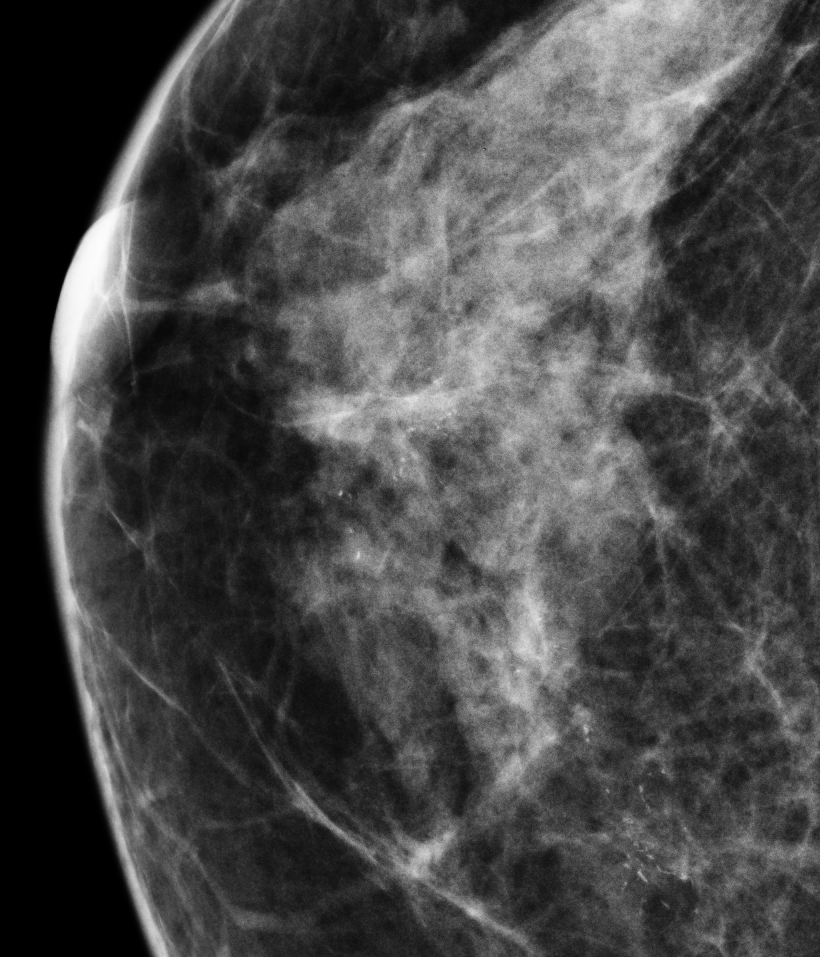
This image is cropped from a mammogram.
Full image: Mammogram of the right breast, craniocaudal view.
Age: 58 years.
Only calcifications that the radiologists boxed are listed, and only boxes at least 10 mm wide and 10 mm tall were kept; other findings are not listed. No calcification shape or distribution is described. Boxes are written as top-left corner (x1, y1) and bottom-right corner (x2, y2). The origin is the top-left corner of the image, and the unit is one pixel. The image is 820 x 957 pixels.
In the image, two boxes mark microcalcifications, at {"x1": 279, "y1": 318, "x2": 484, "y2": 548} and {"x1": 543, "y1": 709, "x2": 734, "y2": 938}.